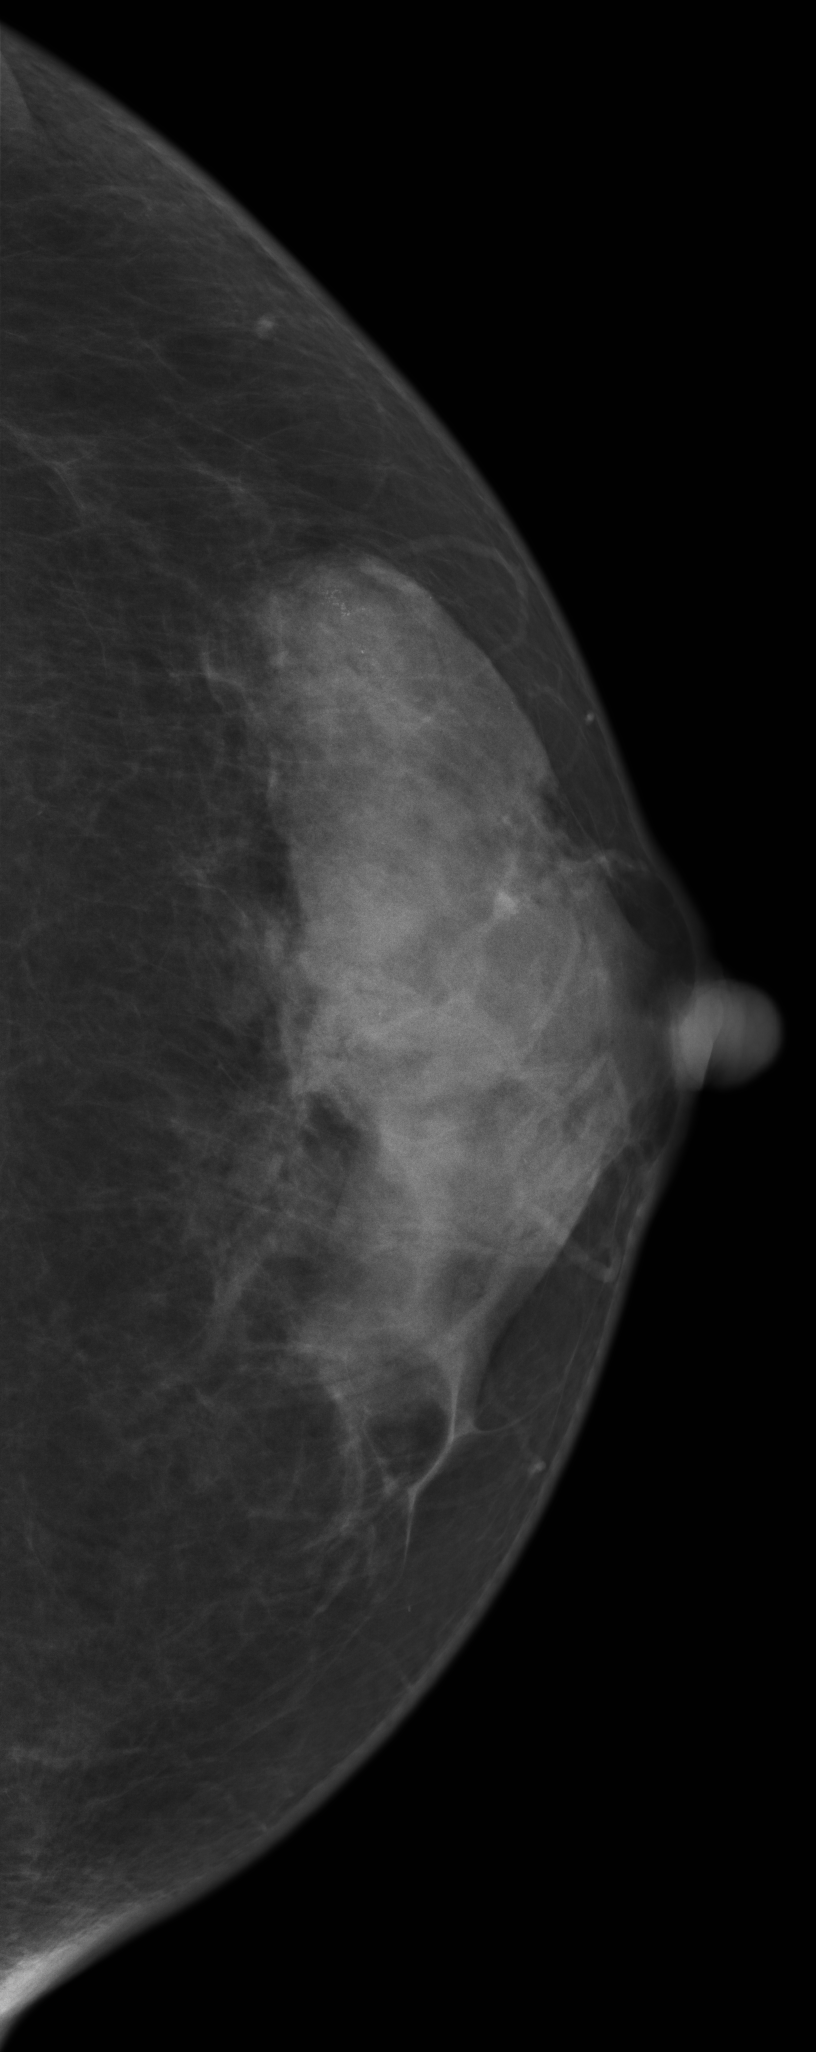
Craniocaudal (CC) view, left breast, digital mammogram.
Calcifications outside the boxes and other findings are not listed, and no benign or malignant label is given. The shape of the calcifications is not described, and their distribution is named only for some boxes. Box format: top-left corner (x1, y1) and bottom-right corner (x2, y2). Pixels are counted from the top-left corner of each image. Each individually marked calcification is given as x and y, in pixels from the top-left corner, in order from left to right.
{"image": 1, "finding": "microcalcifications", "boxes": [{"x1": 302, "y1": 550, "x2": 394, "y2": 674}]}
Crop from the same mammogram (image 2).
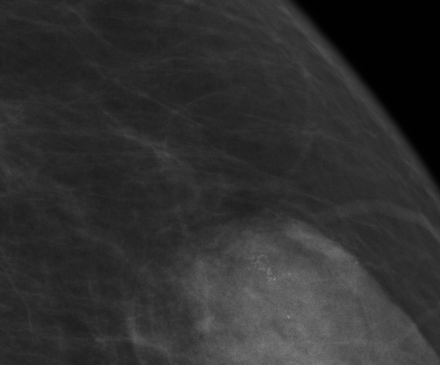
{"image": 2, "finding": "microcalcifications", "boxes": [{"x1": 228, "y1": 215, "x2": 320, "y2": 339}], "calcification_count": 8, "calcifications": [{"x": 248, "y": 268}, {"x": 253, "y": 257}, {"x": 260, "y": 268}, {"x": 262, "y": 255}, {"x": 268, "y": 270}, {"x": 274, "y": 279}, {"x": 288, "y": 316}, {"x": 289, "y": 274}]}